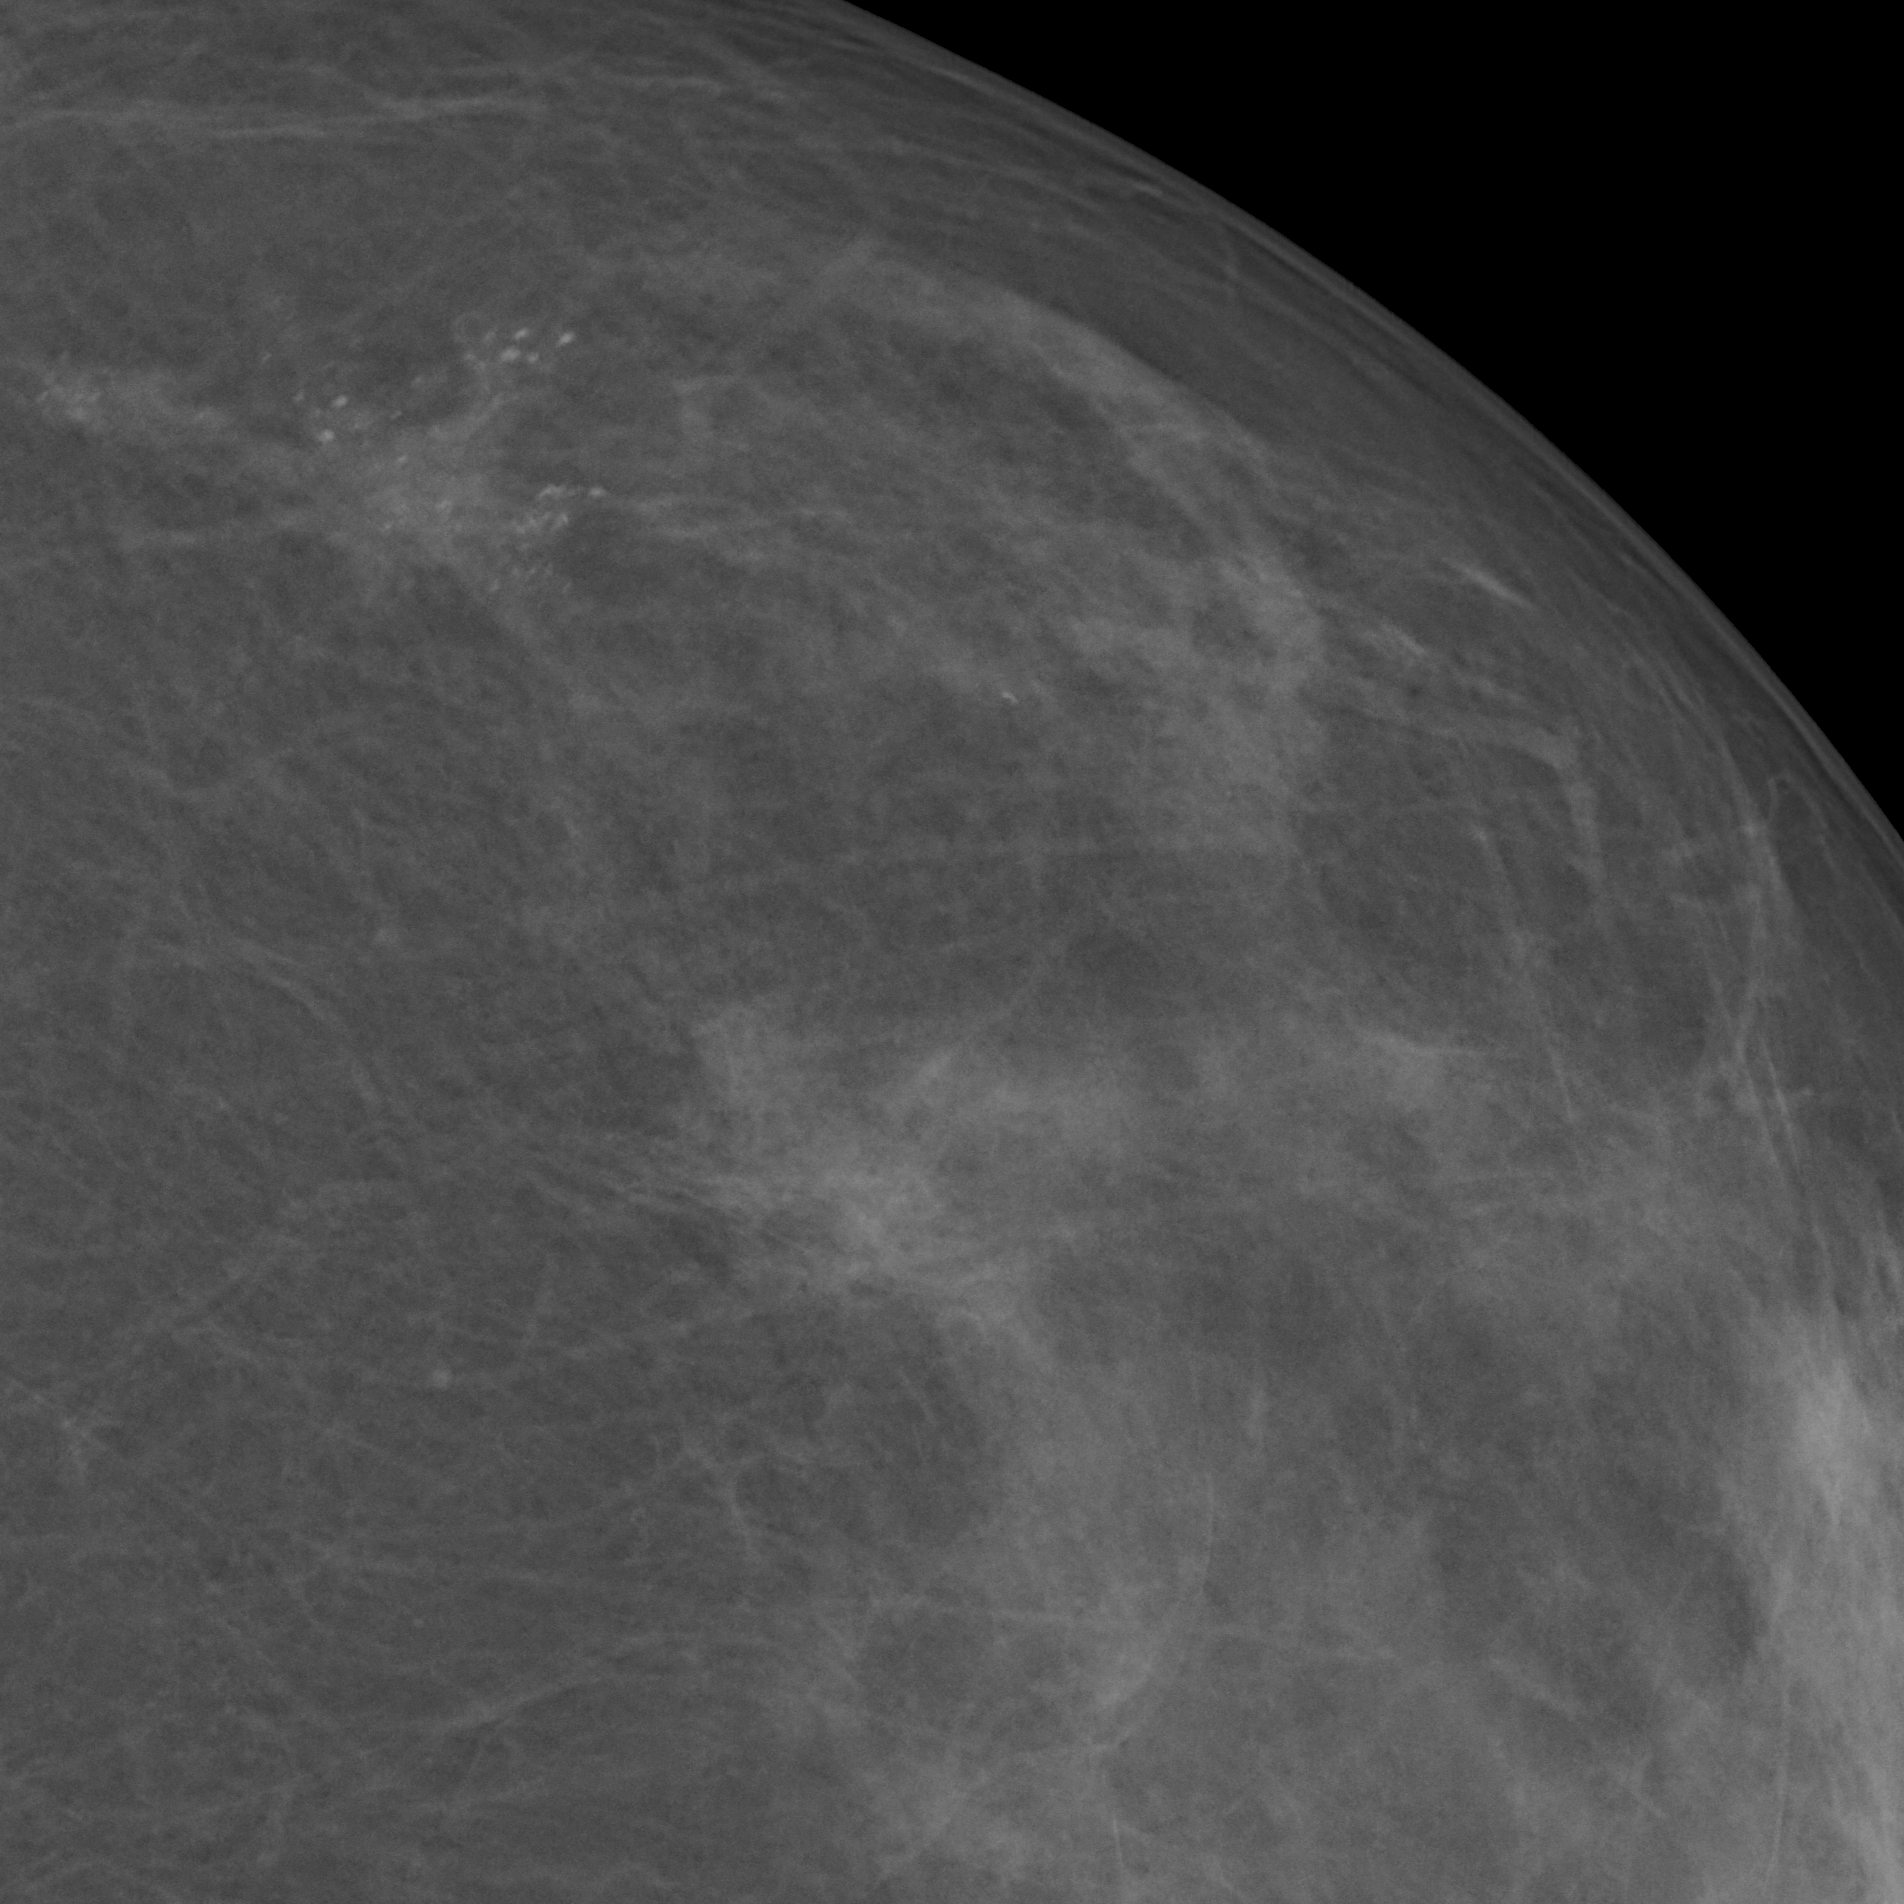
This image is cropped from a mammogram.
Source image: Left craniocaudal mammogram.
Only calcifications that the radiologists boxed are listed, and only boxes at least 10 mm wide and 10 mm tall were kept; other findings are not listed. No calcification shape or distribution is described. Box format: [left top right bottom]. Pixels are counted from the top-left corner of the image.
The radiologists marked calcifications: [31 280 617 635].